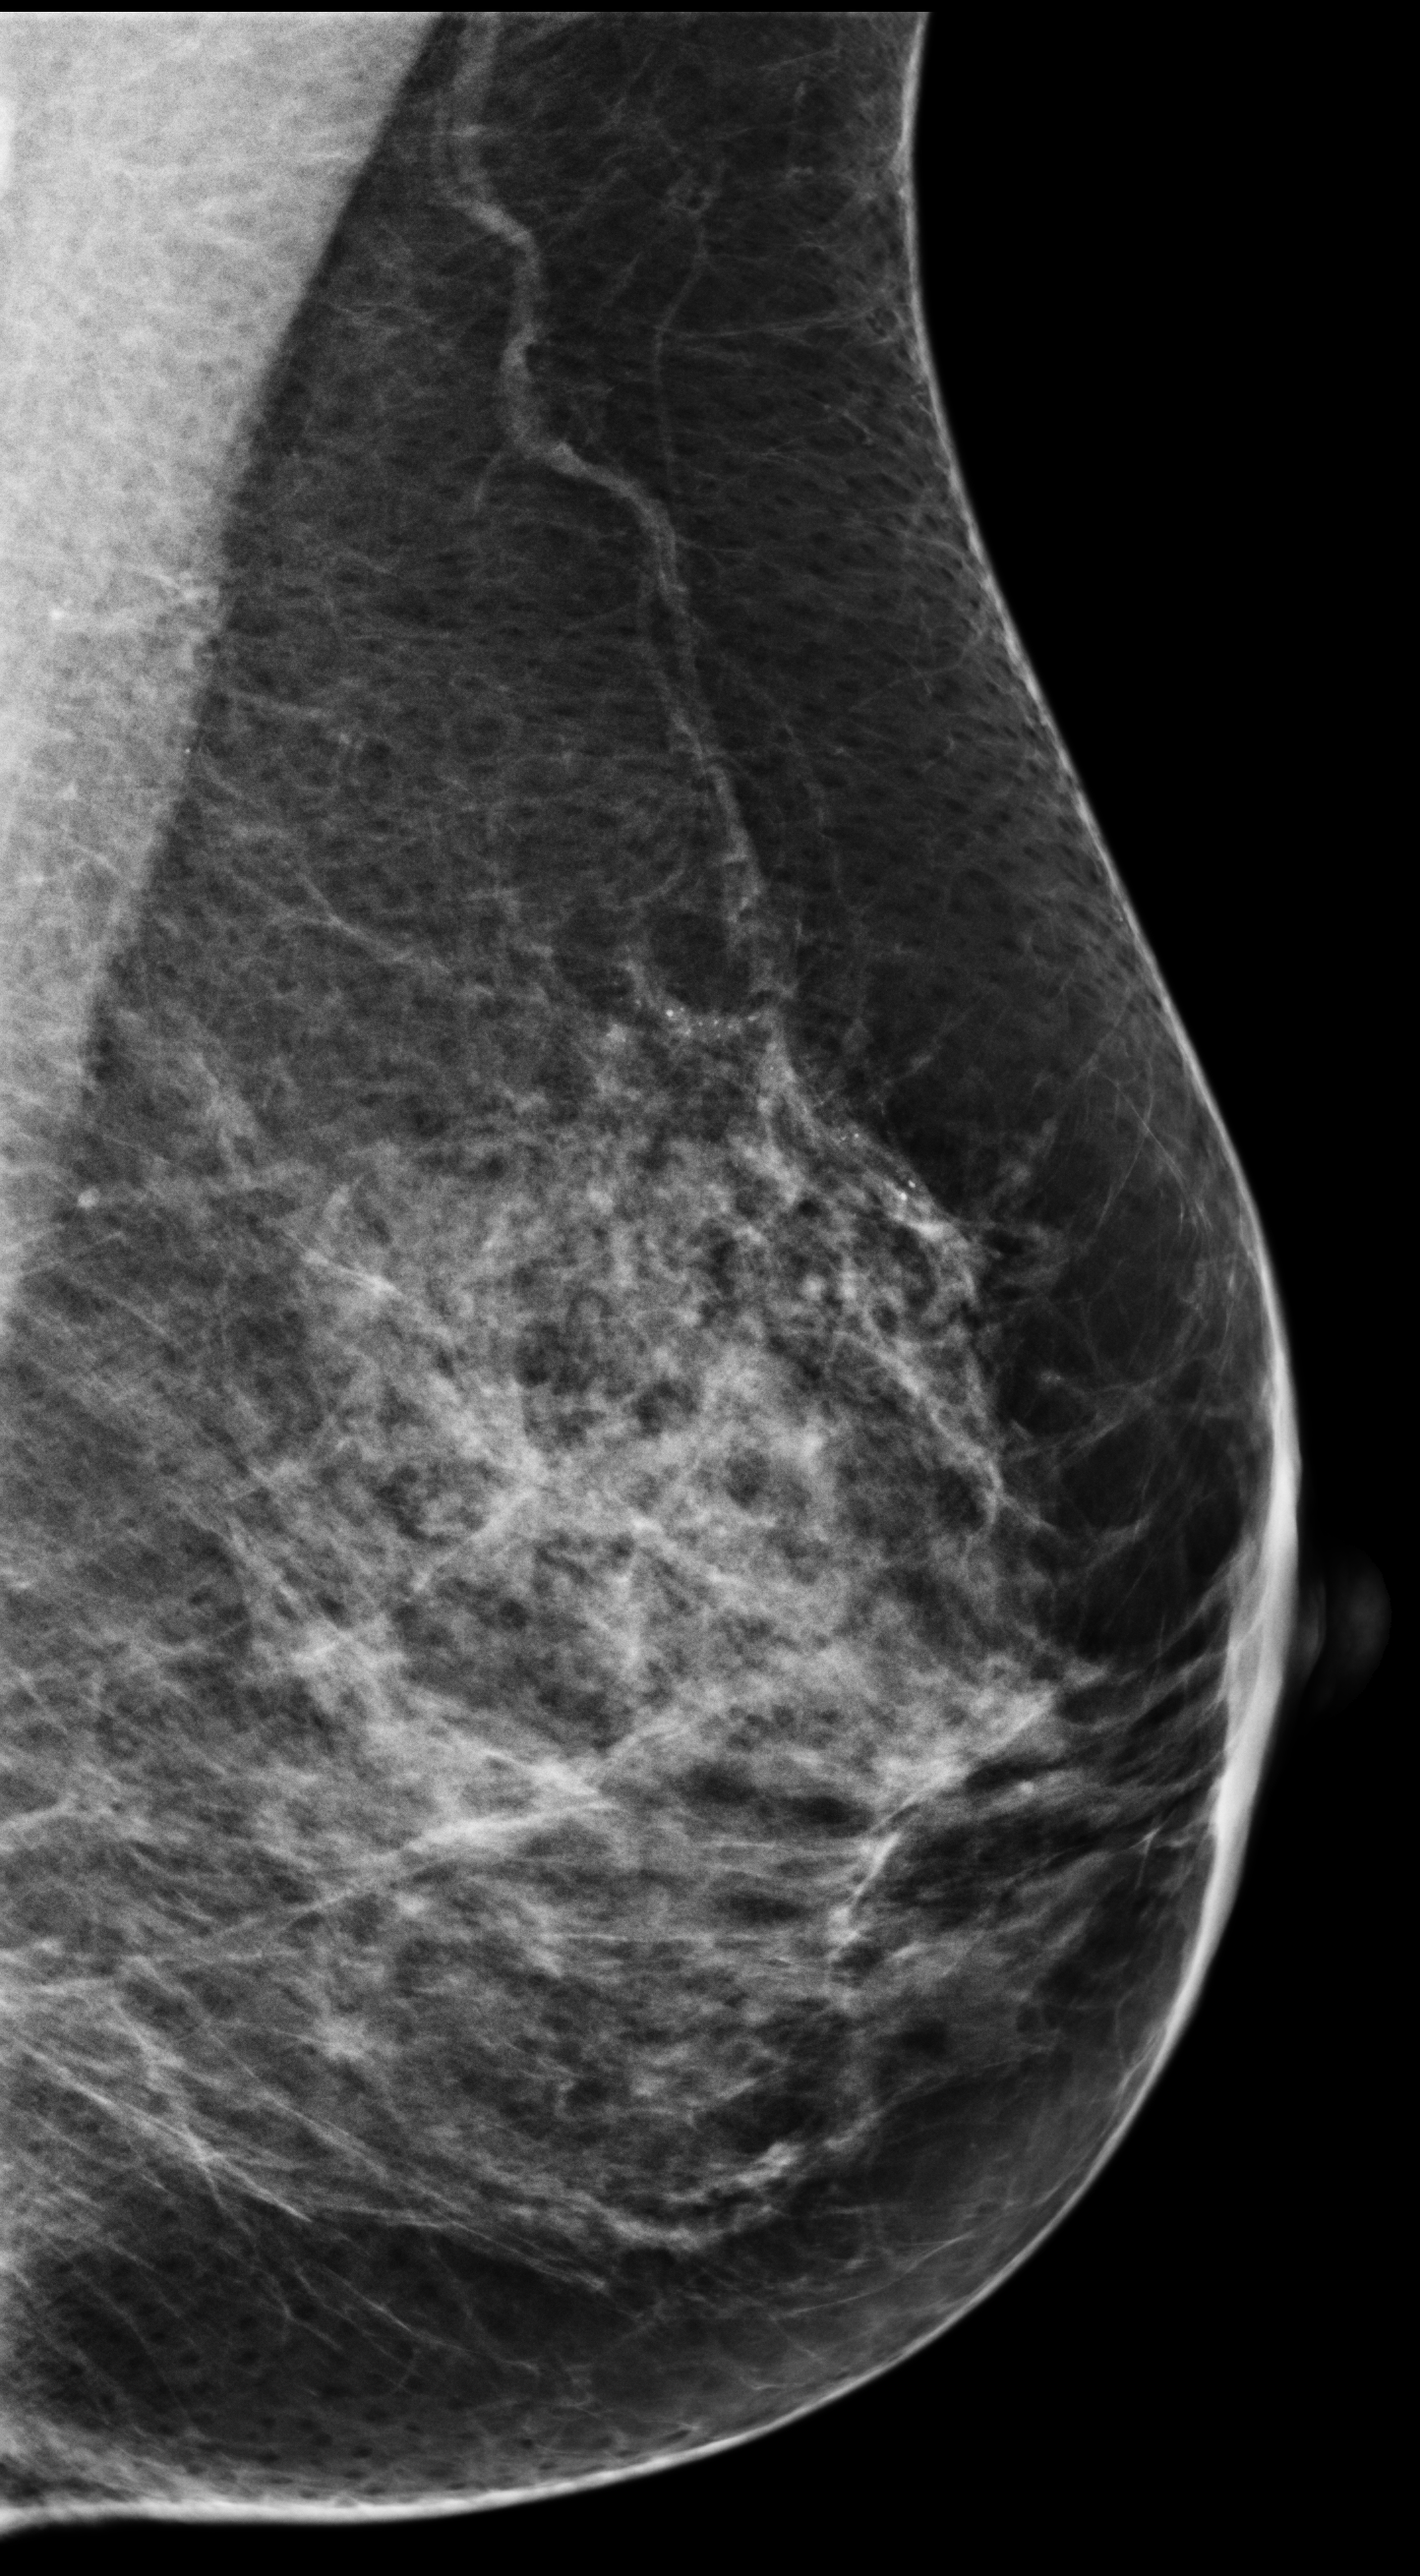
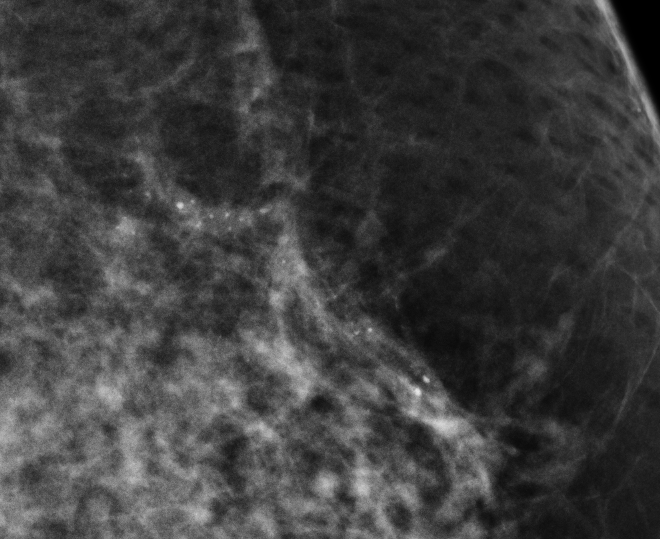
Examination: mammography. Left breast, mediolateral oblique (MLO) view.
Acquired on a Hologic unit.
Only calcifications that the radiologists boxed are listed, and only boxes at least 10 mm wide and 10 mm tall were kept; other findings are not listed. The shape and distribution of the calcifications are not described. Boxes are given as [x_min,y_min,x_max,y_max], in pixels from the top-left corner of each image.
{"image": 1, "finding": "calcifications", "boxes": [[591,936,963,1247]]}
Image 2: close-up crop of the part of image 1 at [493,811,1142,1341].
{"image": 2, "finding": "calcifications", "boxes": [[100,127,478,443]]}